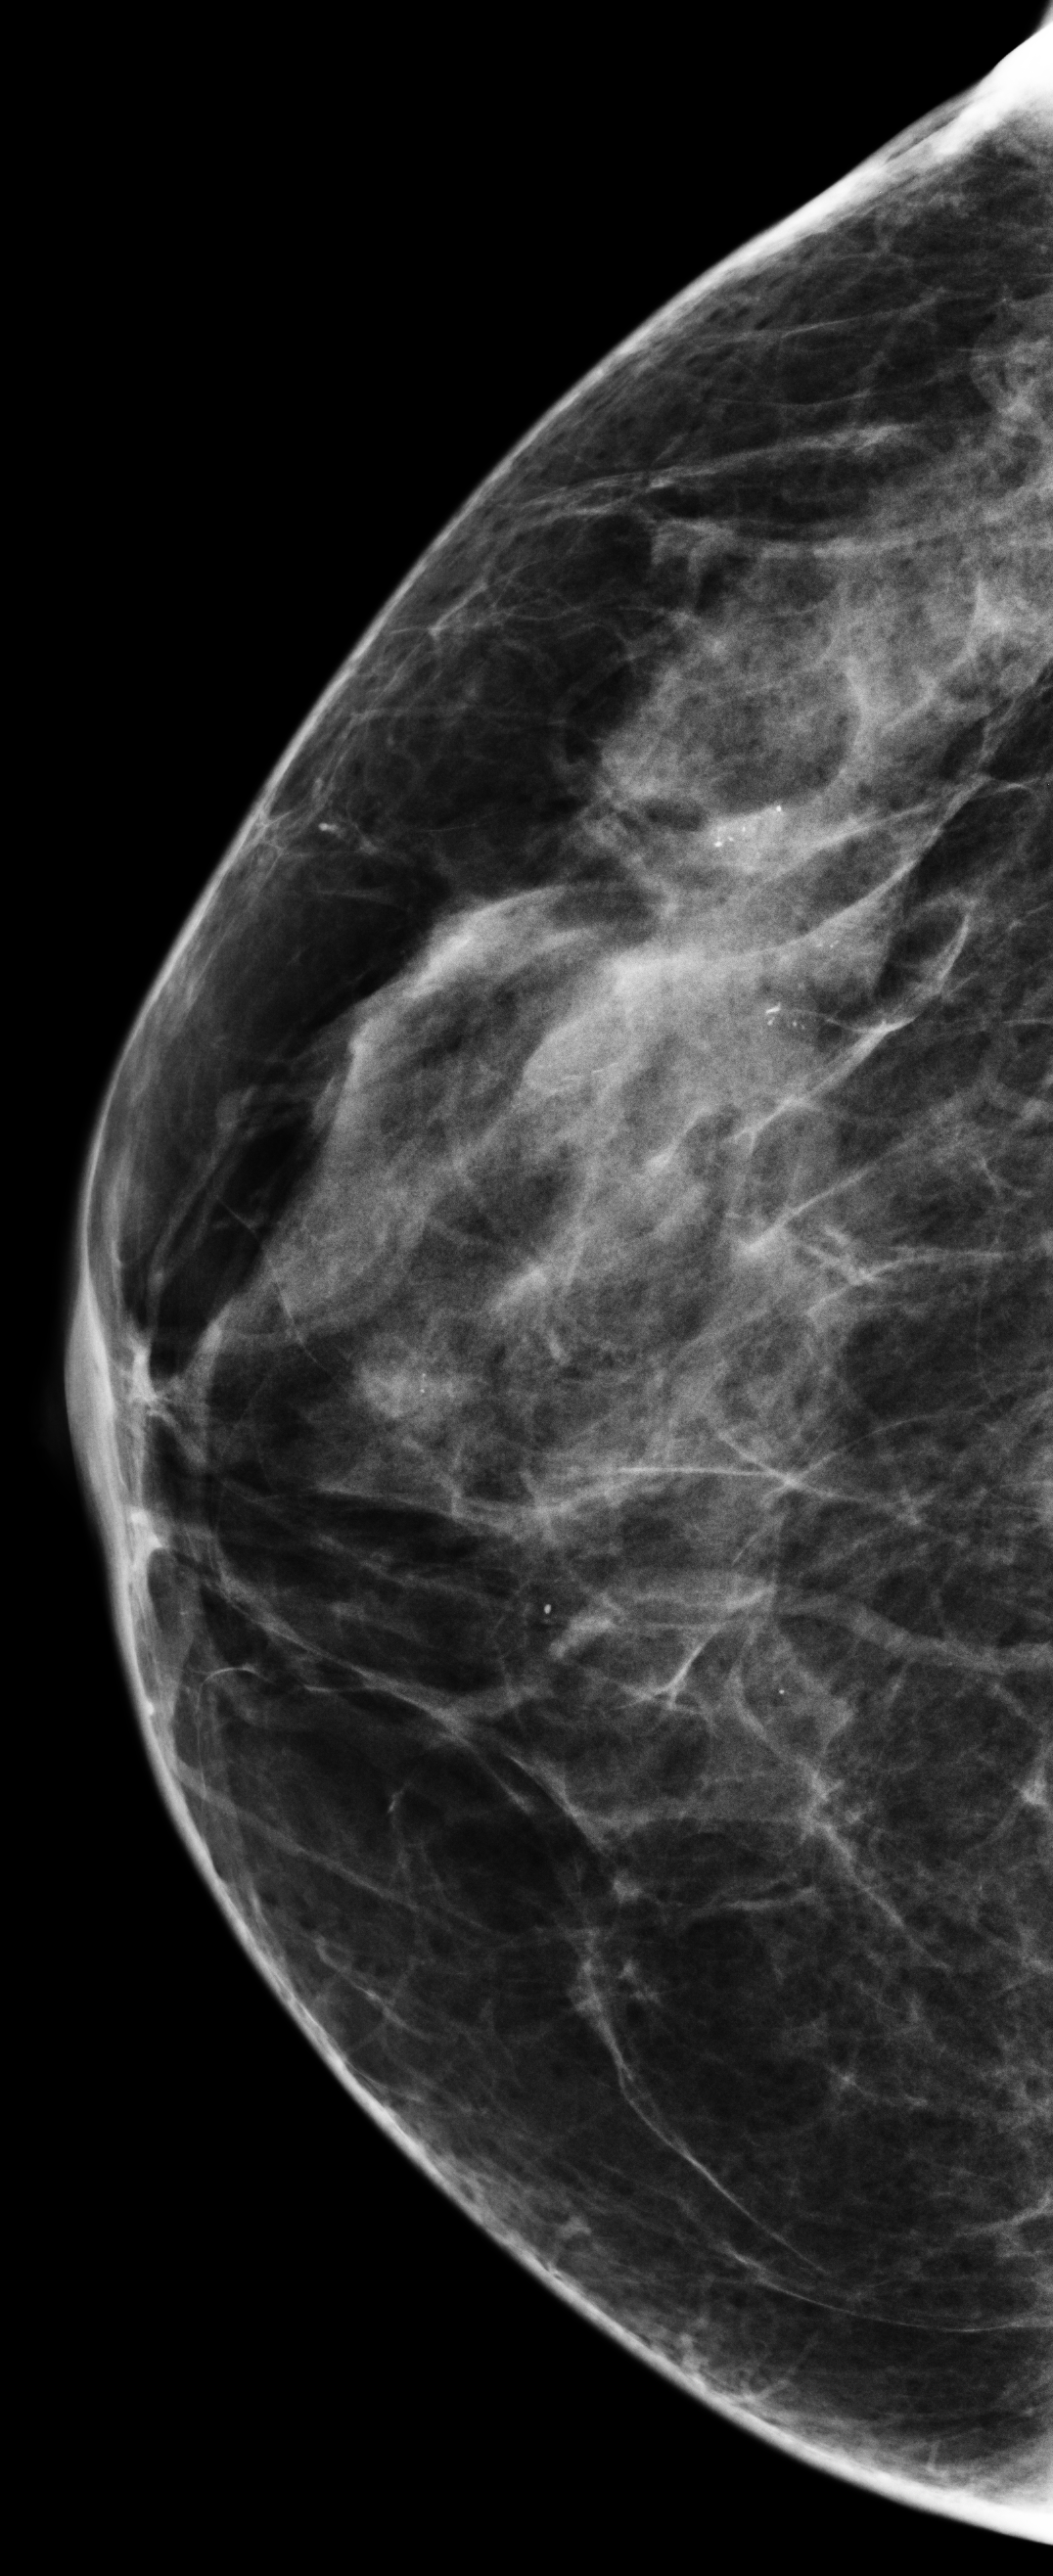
Right CC mammogram.
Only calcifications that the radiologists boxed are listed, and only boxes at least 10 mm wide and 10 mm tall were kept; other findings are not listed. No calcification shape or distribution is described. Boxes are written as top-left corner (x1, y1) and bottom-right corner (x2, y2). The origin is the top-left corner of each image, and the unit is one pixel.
In image 1, one box marks microcalcifications, at (x1=692, y1=792, x2=860, y2=1048).
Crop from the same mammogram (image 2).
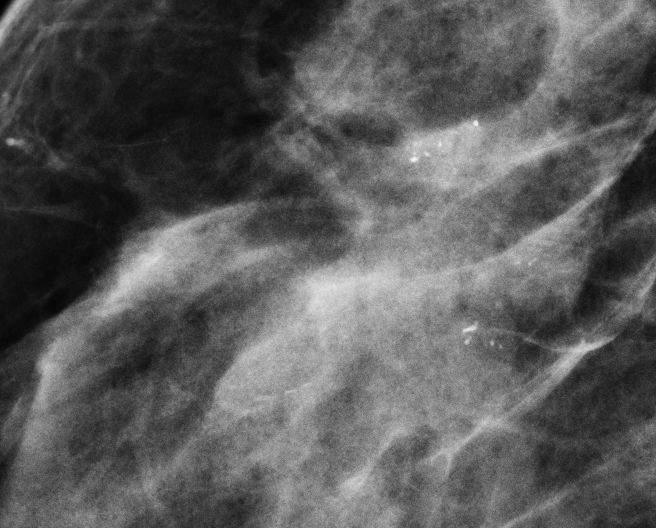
The marked calcifications lie within (x1=387, y1=106, x2=559, y2=368) in image 2.